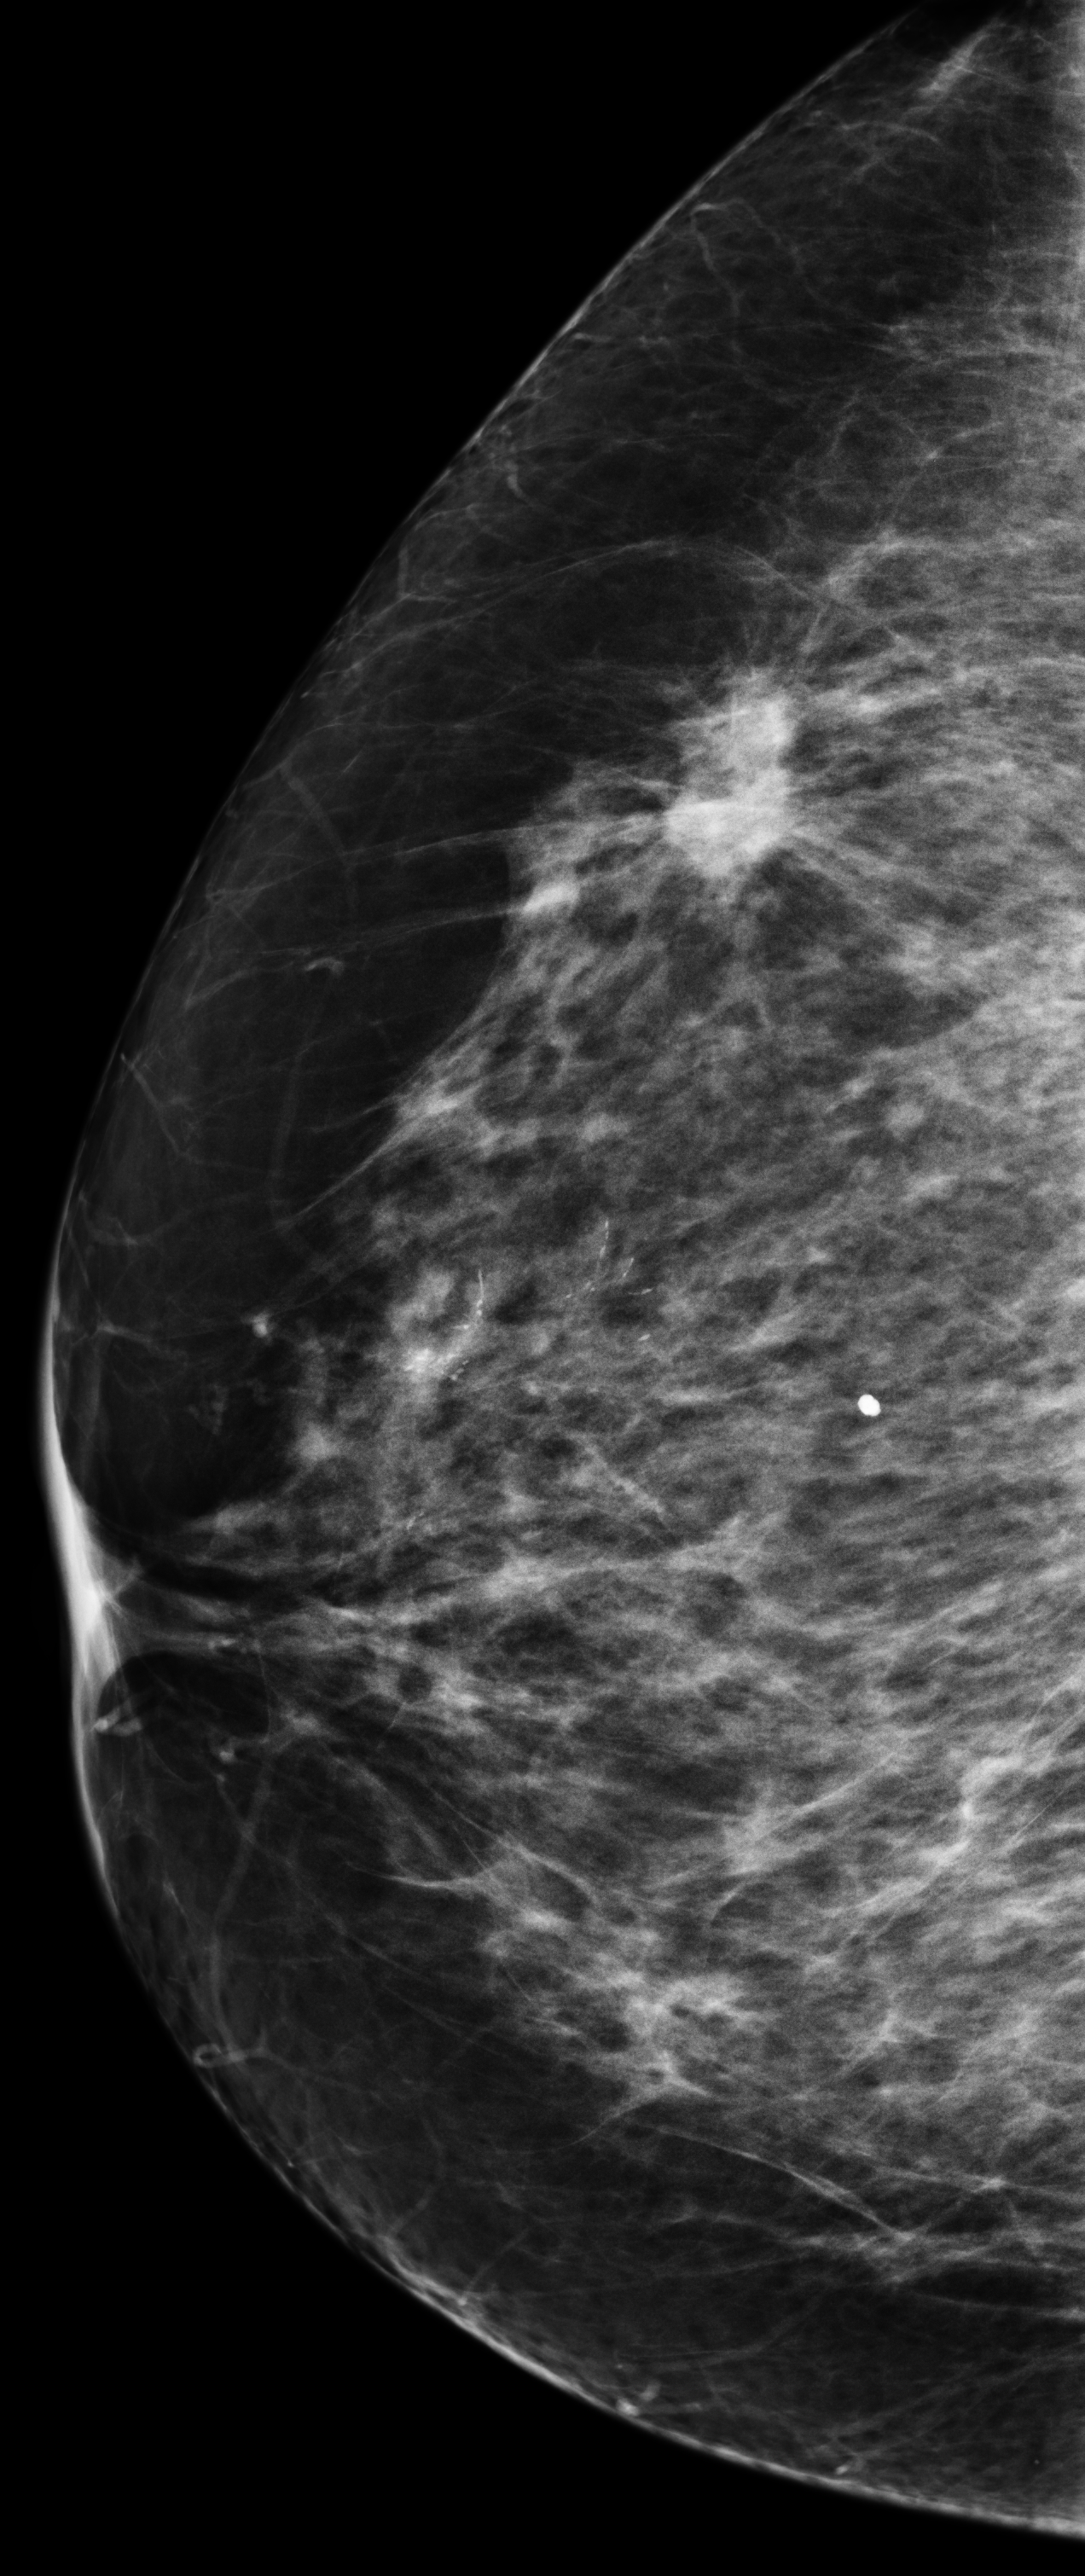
This is the craniocaudal view of the right breast.
Mammography unit: Hologic.
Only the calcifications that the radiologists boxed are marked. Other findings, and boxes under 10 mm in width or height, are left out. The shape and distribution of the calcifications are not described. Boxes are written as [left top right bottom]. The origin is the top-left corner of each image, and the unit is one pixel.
Marked in image 1: microcalcifications, at [367 1204 687 1415].
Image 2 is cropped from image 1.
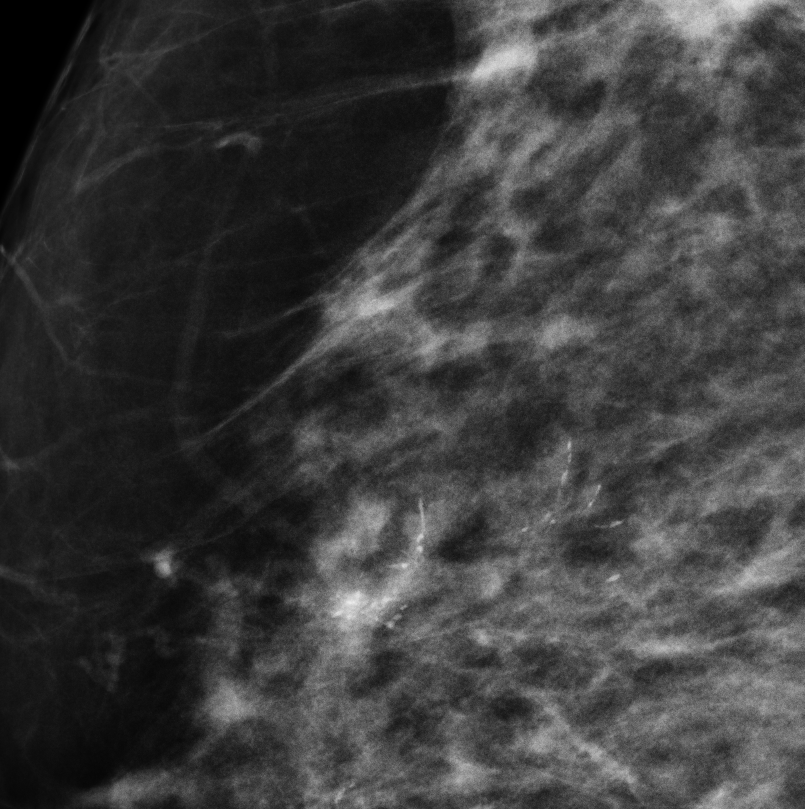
The marked calcifications lie within [288 421 663 669] in image 2.